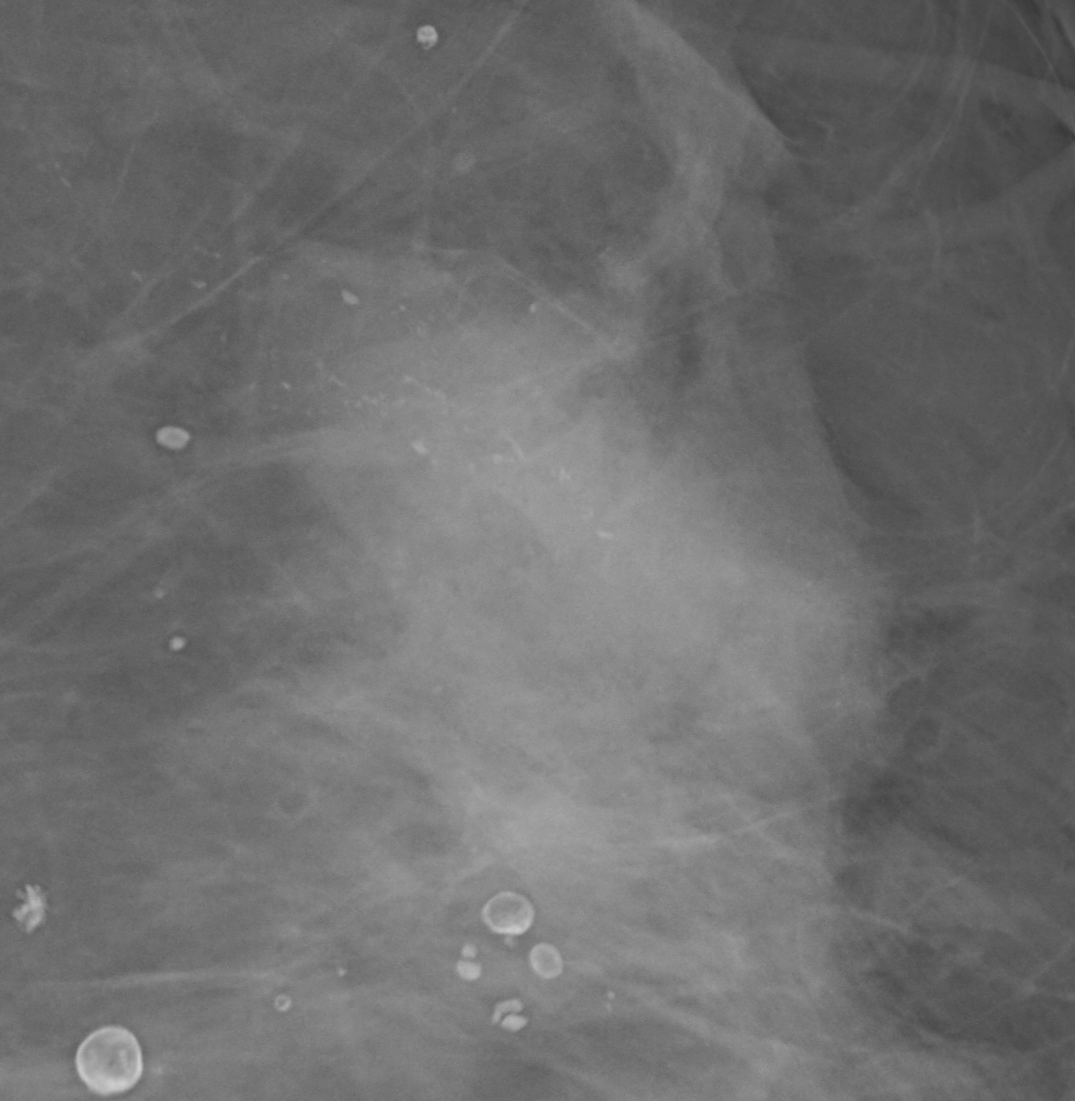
Cropped detail of a digital mammogram.
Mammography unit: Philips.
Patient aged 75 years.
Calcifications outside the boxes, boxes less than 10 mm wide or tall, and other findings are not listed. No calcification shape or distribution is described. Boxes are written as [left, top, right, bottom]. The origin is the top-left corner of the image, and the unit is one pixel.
In the image, one box marks microcalcifications, at [196, 216, 645, 560].